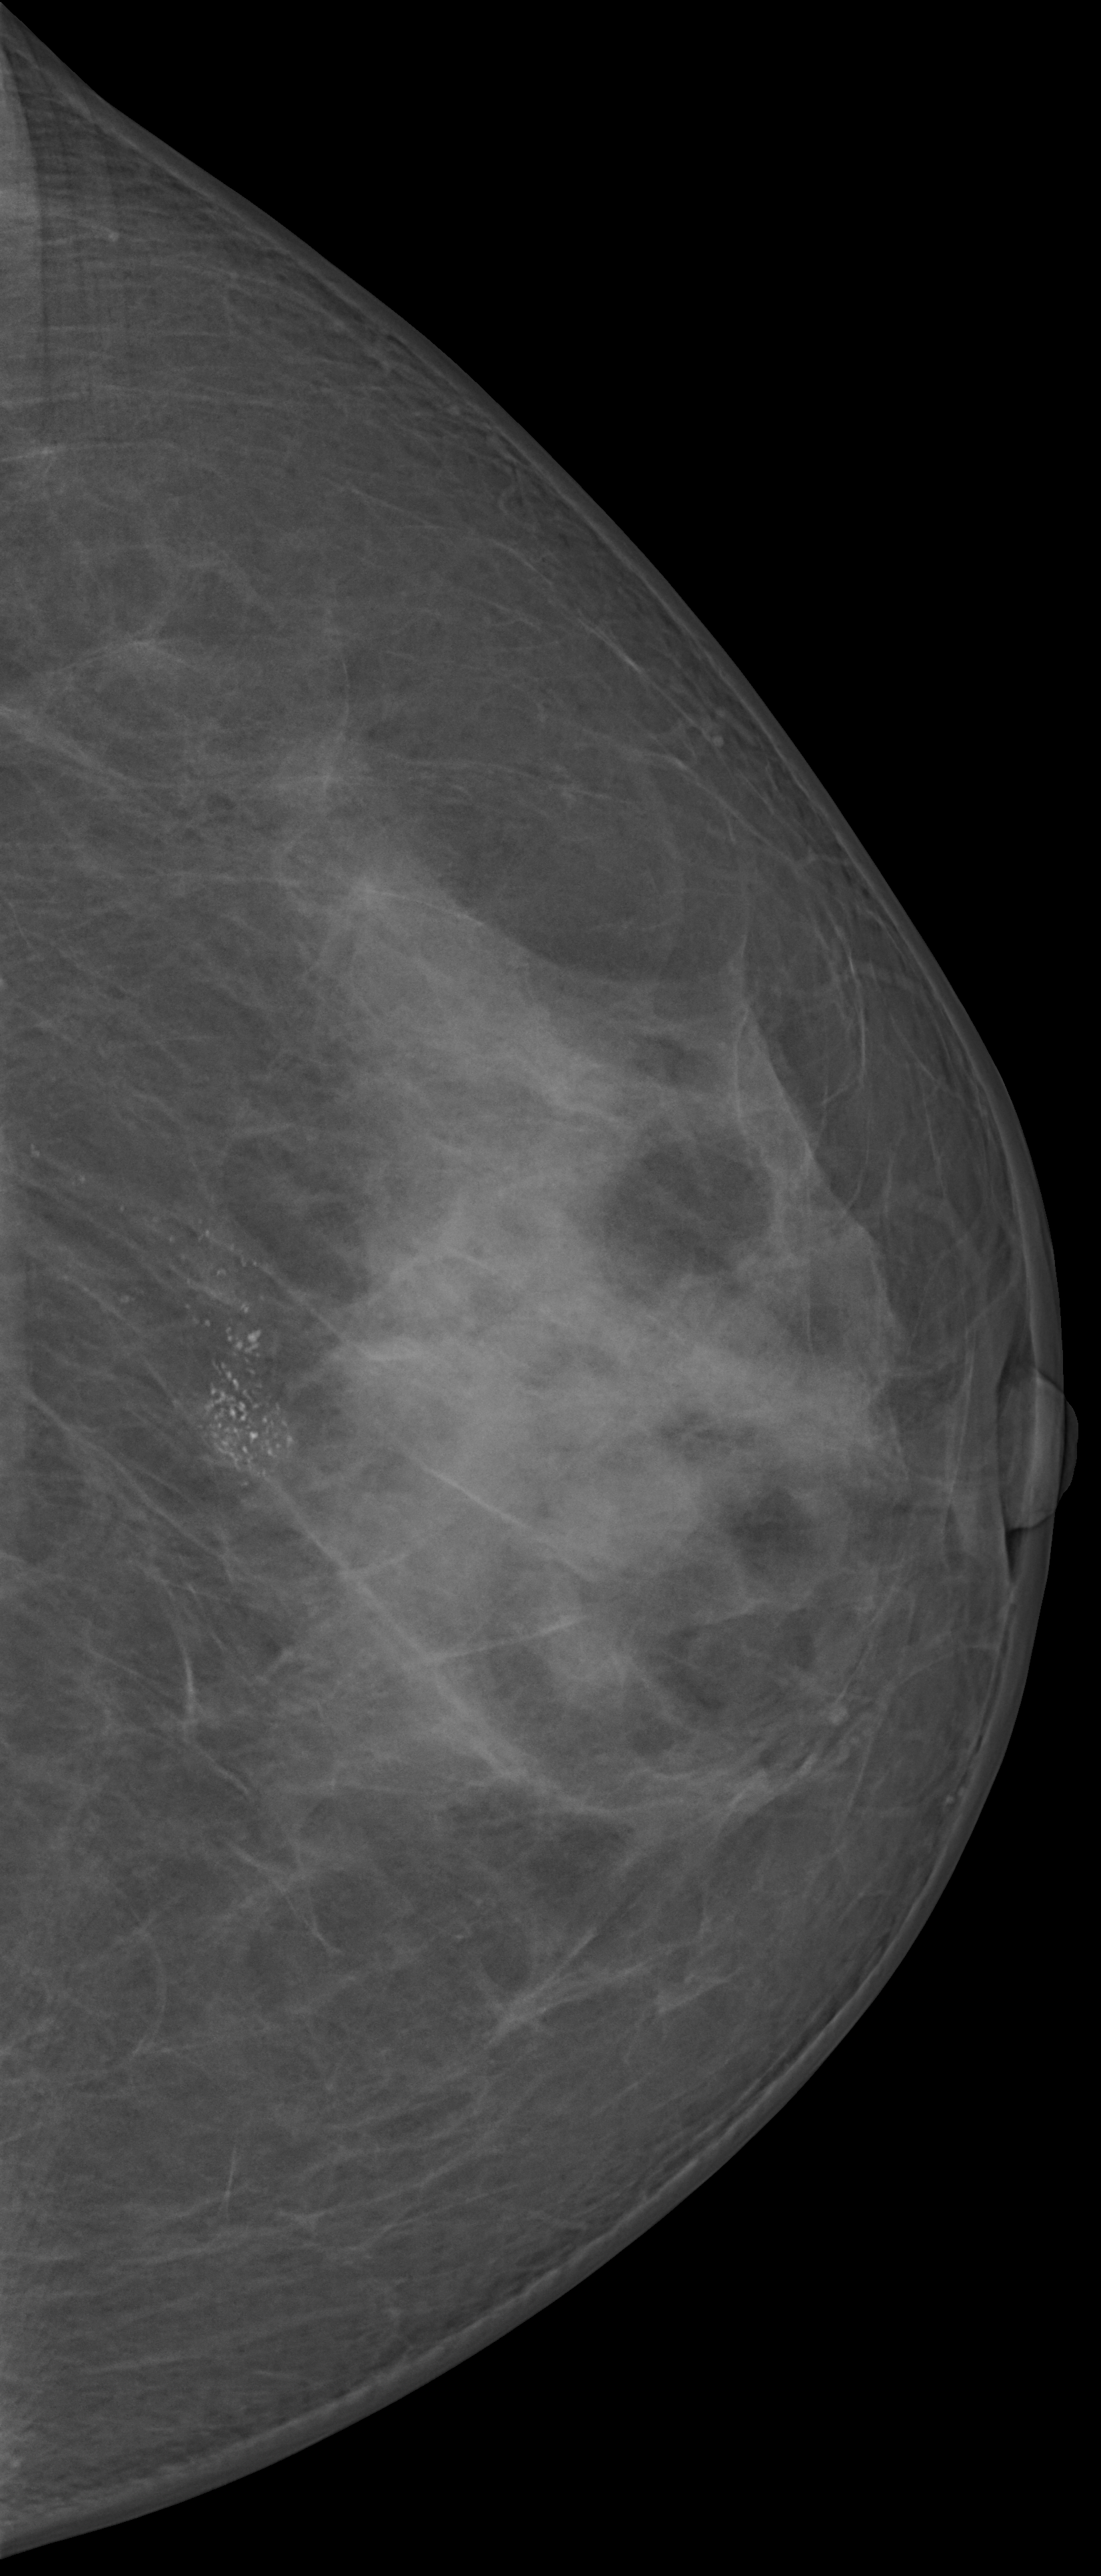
Left craniocaudal mammogram.
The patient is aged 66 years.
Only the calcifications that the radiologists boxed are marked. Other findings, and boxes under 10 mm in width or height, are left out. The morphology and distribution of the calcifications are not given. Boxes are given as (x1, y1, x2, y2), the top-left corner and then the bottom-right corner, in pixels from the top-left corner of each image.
The radiologists marked microcalcifications in image 1: (11, 1114, 305, 1491).
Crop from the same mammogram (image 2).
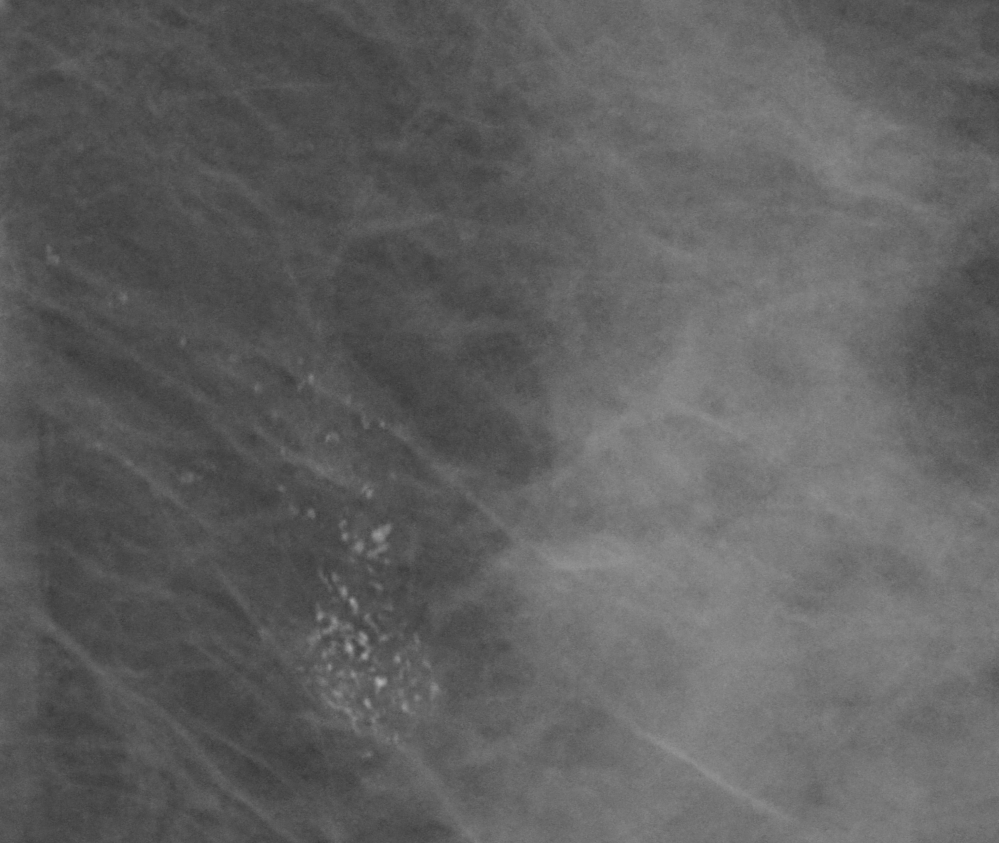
The marked calcifications lie within (17, 200, 458, 766) in image 2.